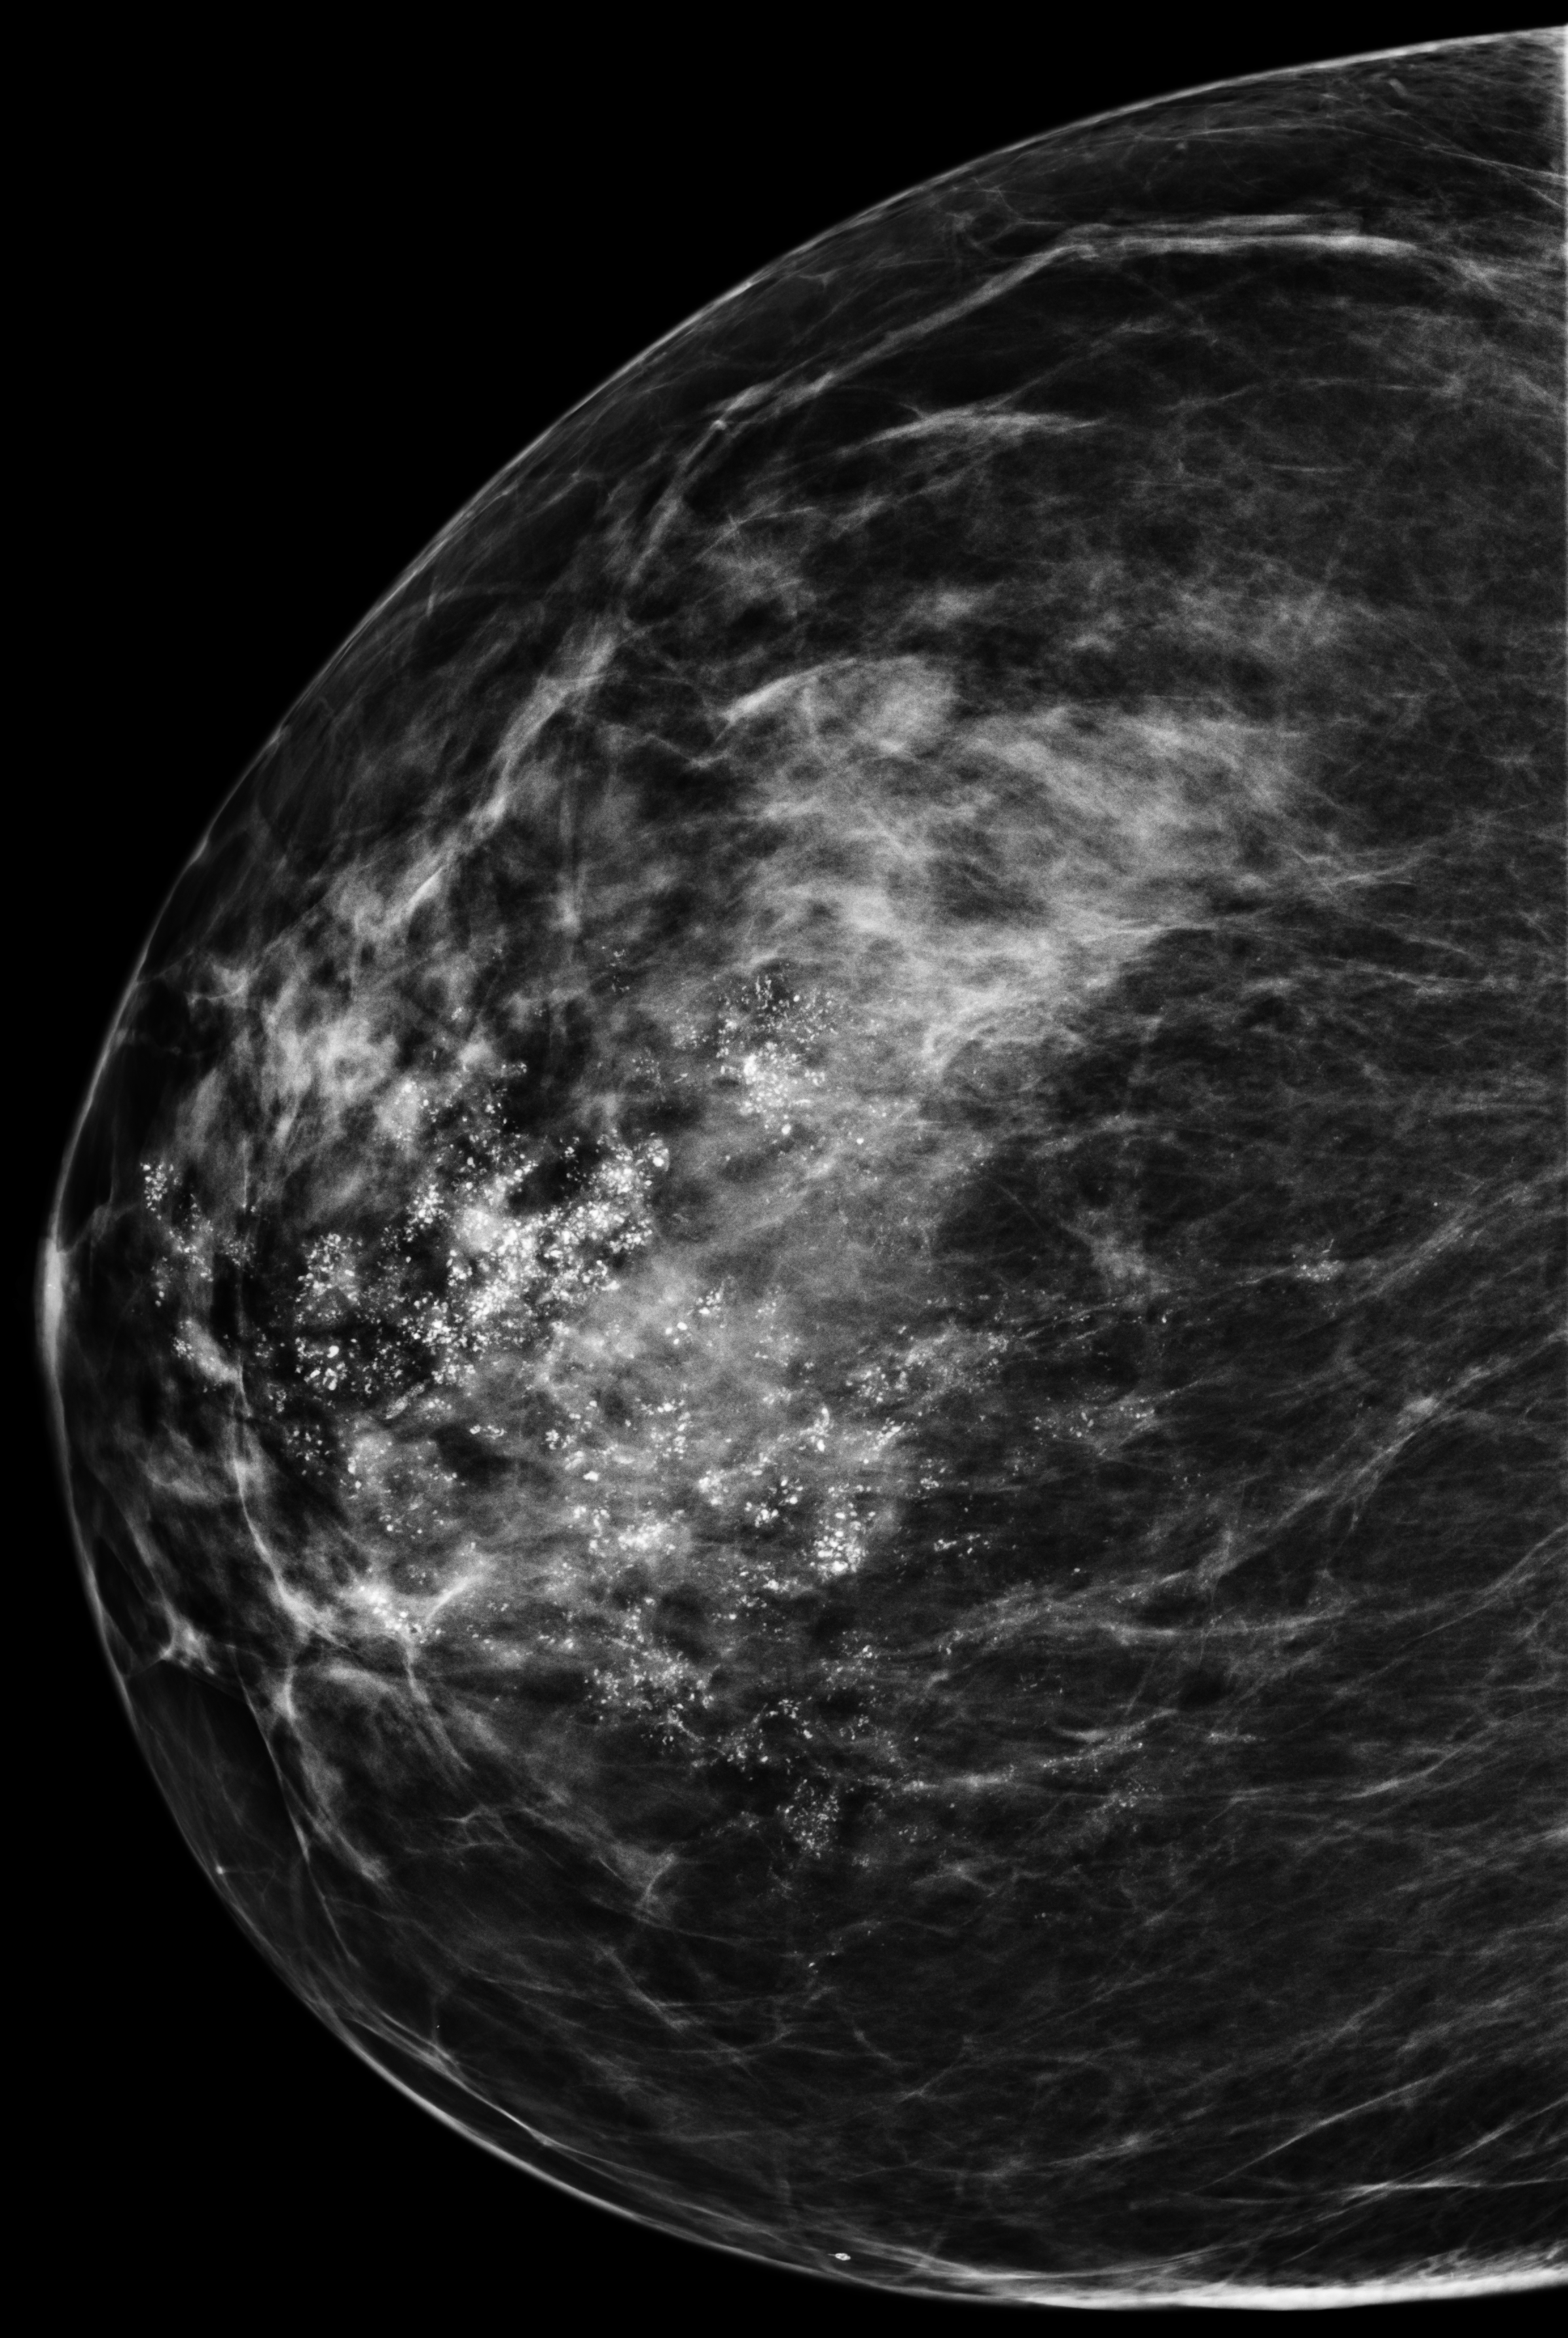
Digital mammography, right breast, craniocaudal projection.
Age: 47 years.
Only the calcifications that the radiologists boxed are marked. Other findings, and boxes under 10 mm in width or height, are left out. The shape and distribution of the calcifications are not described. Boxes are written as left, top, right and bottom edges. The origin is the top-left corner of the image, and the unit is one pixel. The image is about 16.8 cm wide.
Marked calcifications: (left=76, top=898, right=1523, bottom=2017)
Box size (width x height): about 155 x 120 mm